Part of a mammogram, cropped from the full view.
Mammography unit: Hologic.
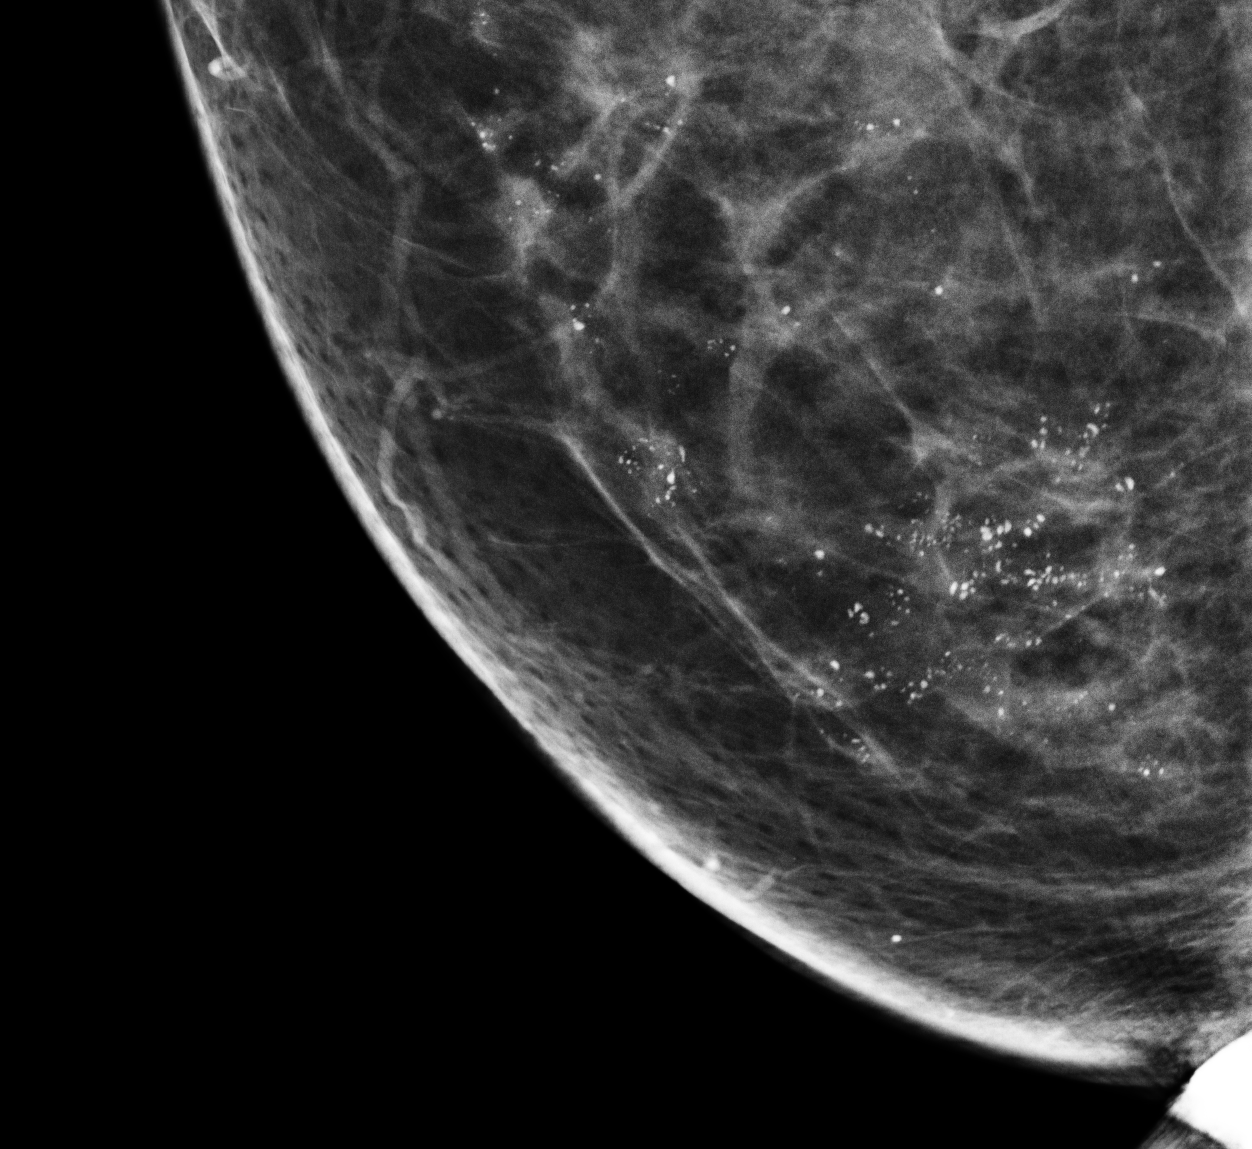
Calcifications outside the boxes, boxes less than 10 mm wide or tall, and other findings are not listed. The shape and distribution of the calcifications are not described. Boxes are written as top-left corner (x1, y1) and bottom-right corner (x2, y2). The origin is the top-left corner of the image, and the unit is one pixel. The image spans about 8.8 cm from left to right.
{"finding": "microcalcifications", "boxes": [{"x1": 808, "y1": 378, "x2": 1193, "y2": 797}], "box_sizes": ["27 x 29 mm"]}